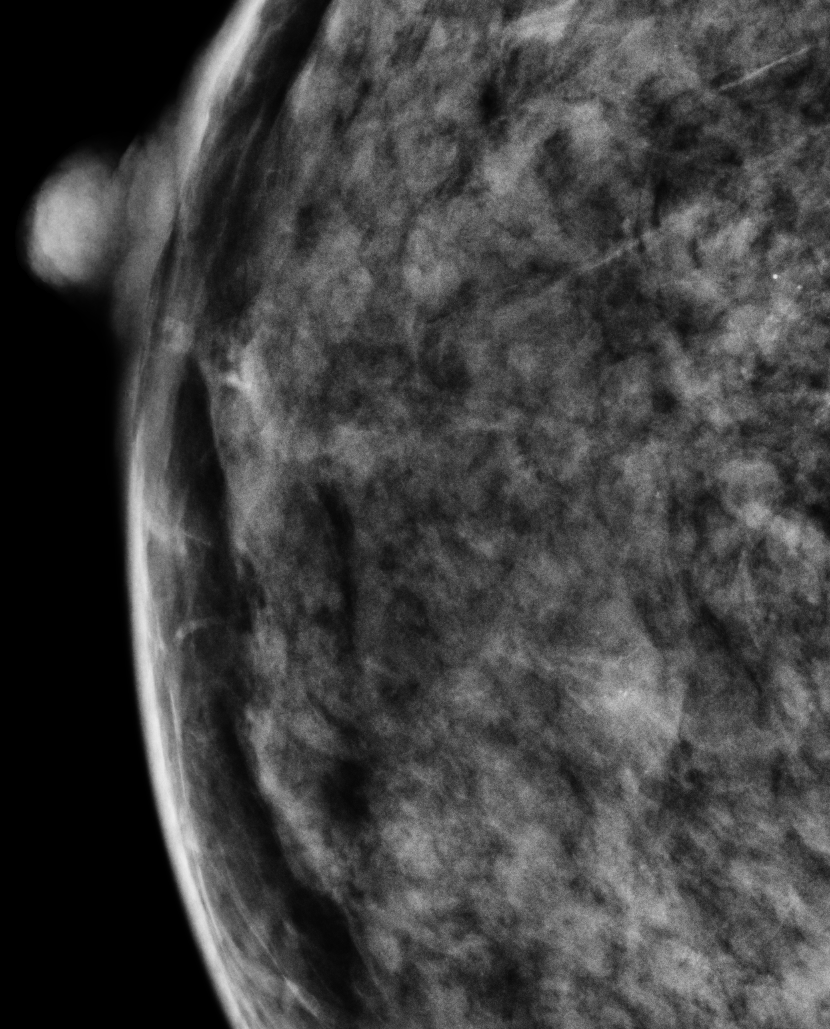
This image is cropped from a mammogram.
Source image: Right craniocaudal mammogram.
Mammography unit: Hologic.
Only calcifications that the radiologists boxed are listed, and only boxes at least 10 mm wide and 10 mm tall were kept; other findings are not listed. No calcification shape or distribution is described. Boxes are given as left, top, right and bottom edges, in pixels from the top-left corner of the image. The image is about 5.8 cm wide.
Marked: calcifications, at (left=484, top=587, right=732, bottom=796).
Size of the box: about 17 x 15 mm (width x height).